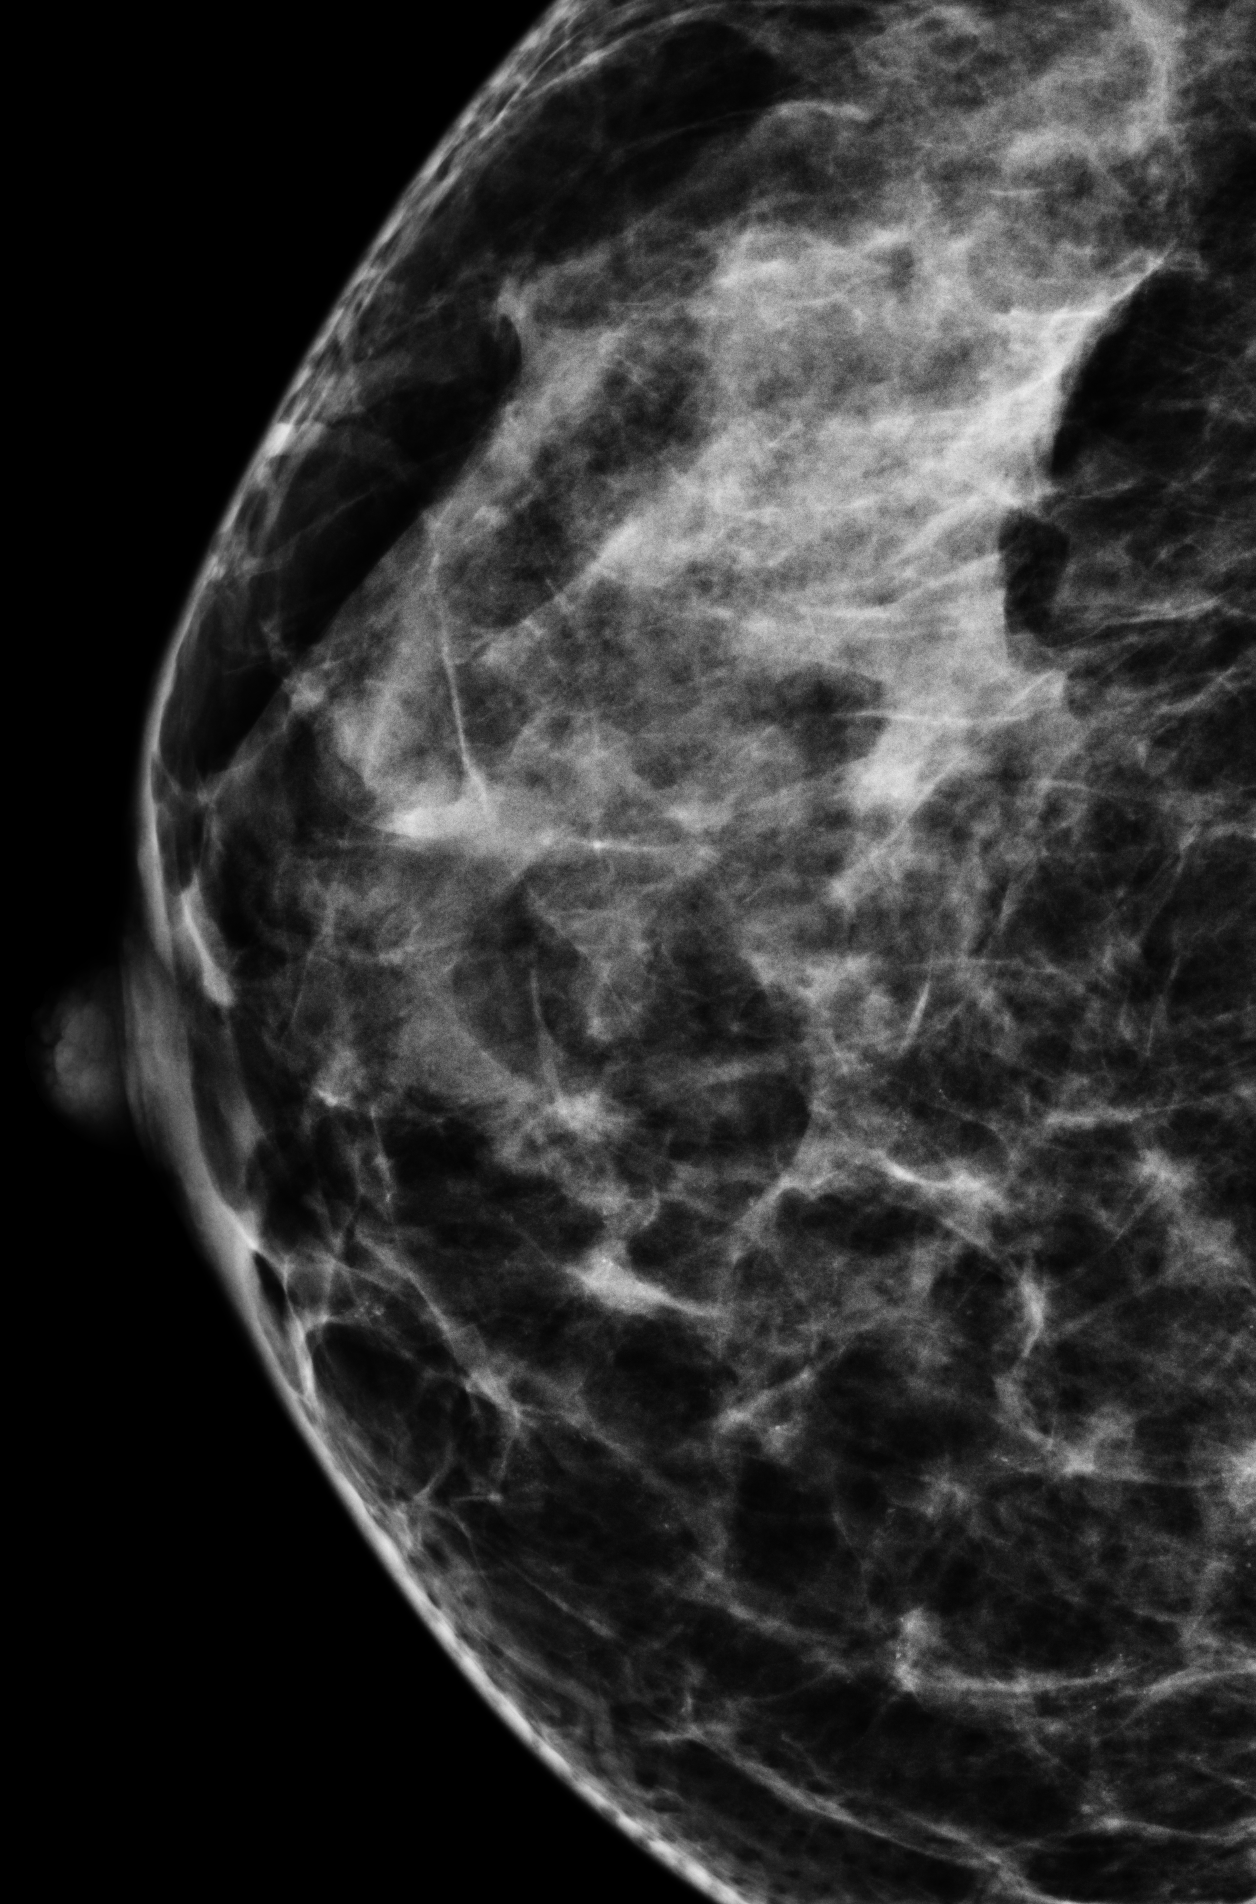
Cropped detail of a digital mammogram.
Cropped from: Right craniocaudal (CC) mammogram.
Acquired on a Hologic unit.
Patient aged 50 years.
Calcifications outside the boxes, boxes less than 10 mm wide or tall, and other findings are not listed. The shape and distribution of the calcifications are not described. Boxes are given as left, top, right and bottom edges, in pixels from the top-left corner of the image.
Calcifications are marked (one box): {"left": 322, "top": 1137, "right": 1143, "bottom": 1875}.